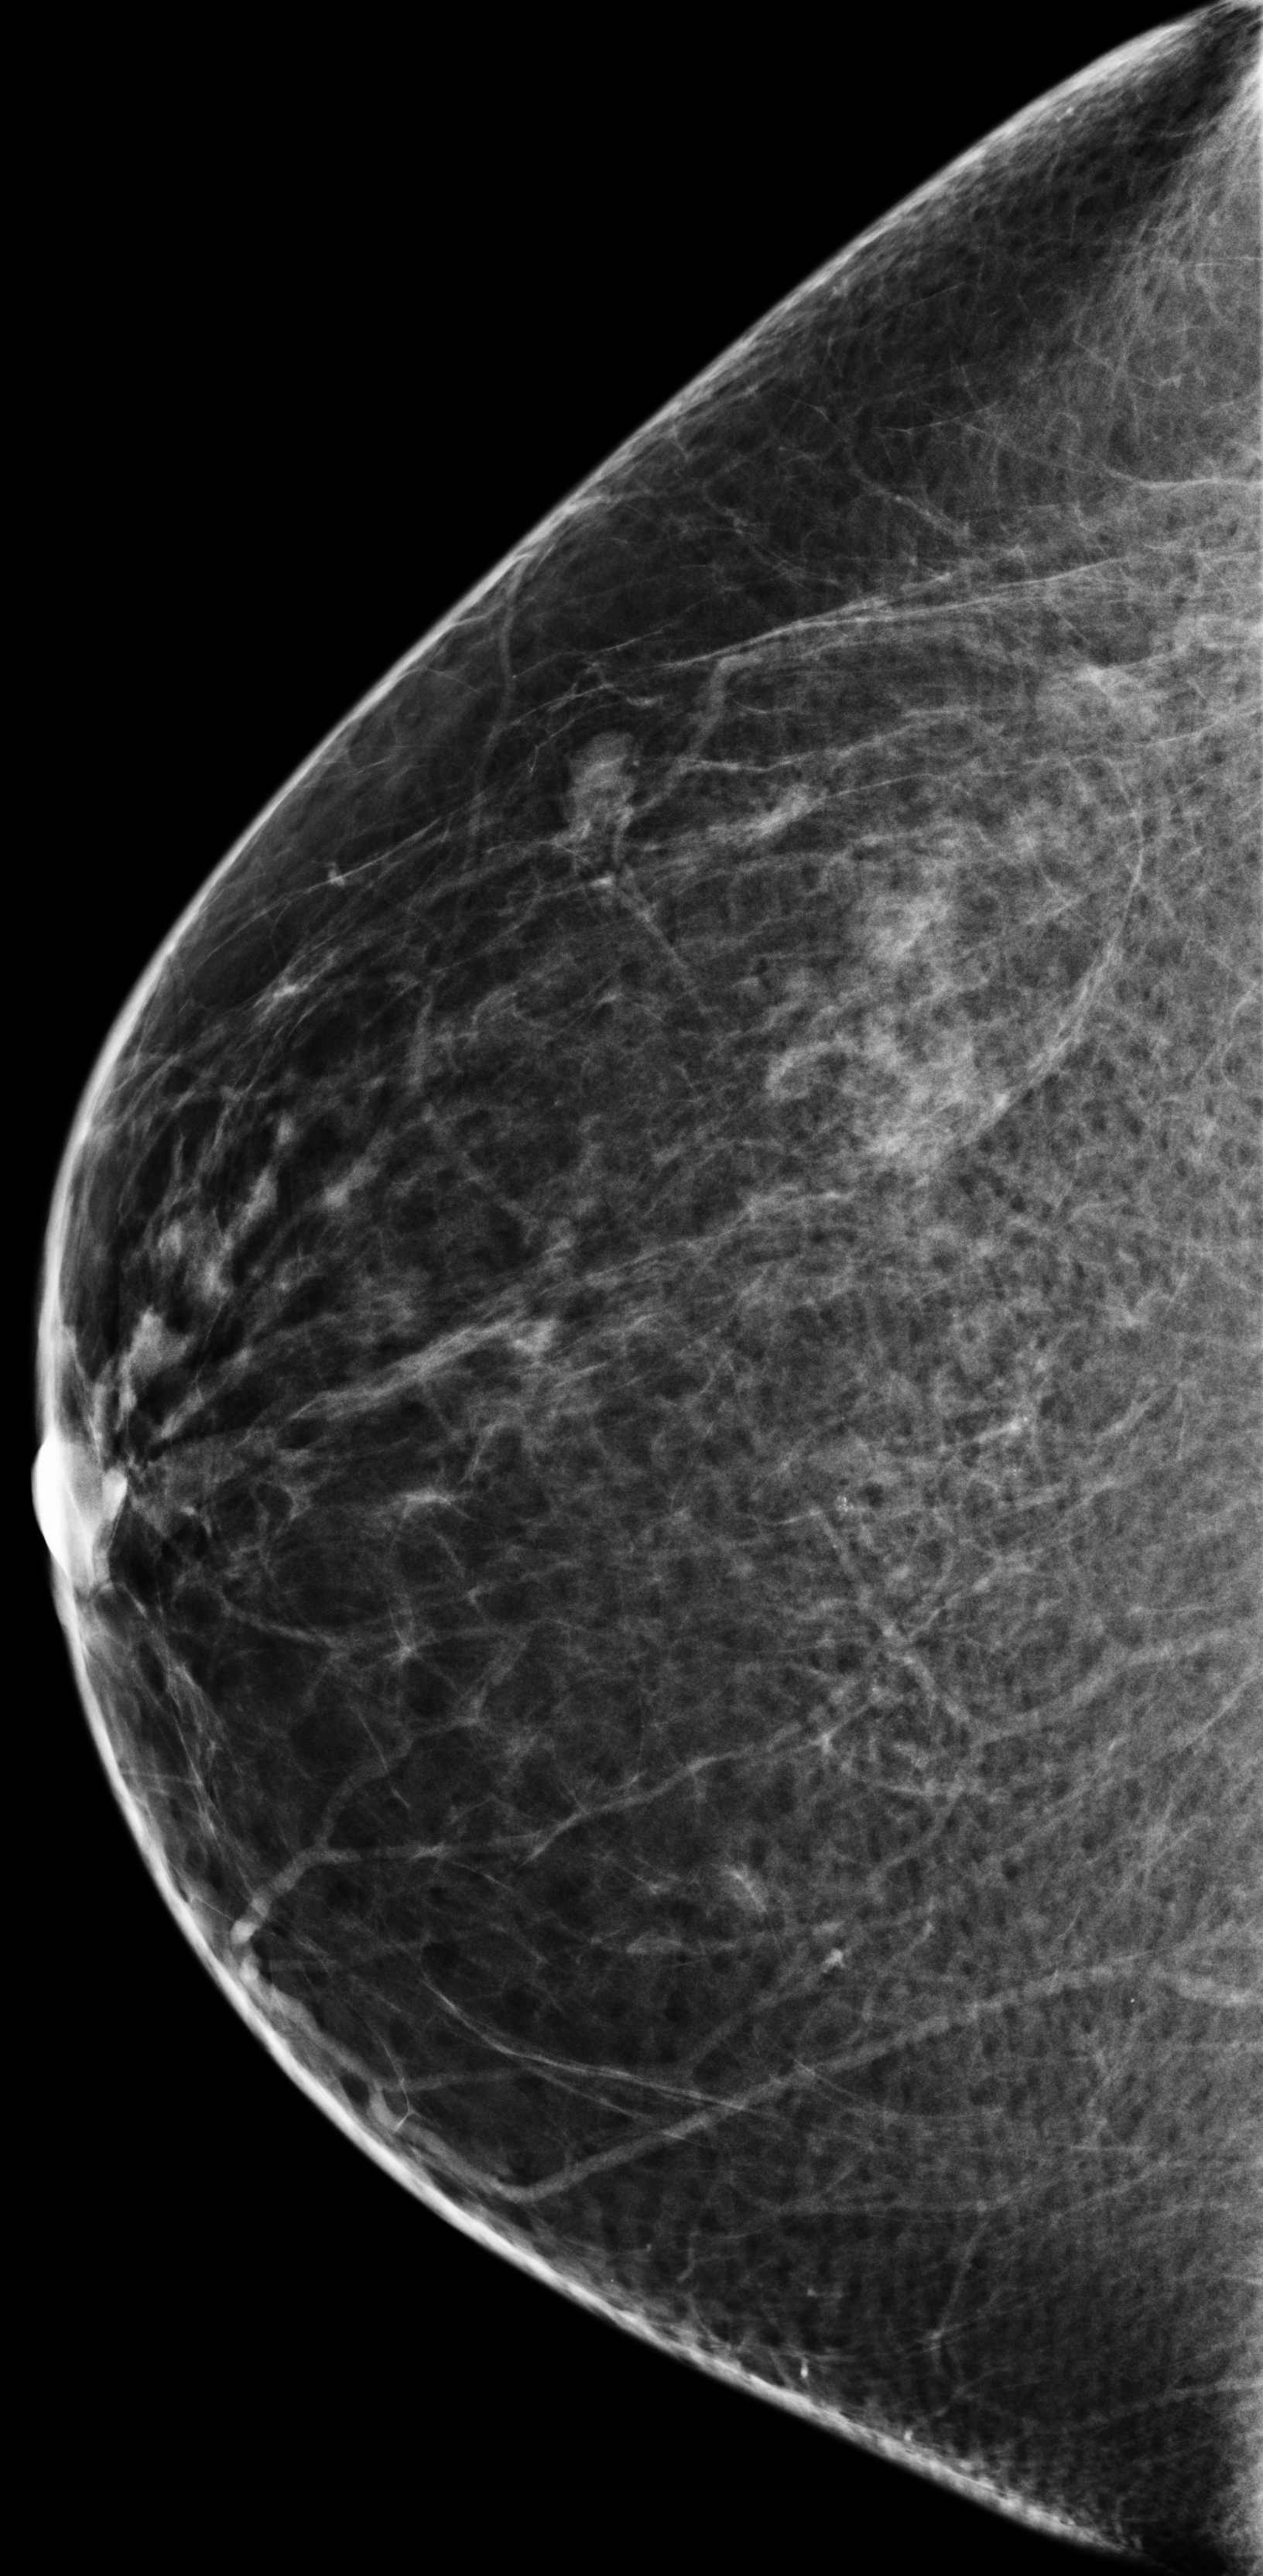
Right CC mammogram.
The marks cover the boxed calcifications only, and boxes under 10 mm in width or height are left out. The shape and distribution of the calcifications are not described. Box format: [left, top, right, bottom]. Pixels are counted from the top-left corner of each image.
Marked microcalcifications in image 1: [811, 1365, 1061, 1533]
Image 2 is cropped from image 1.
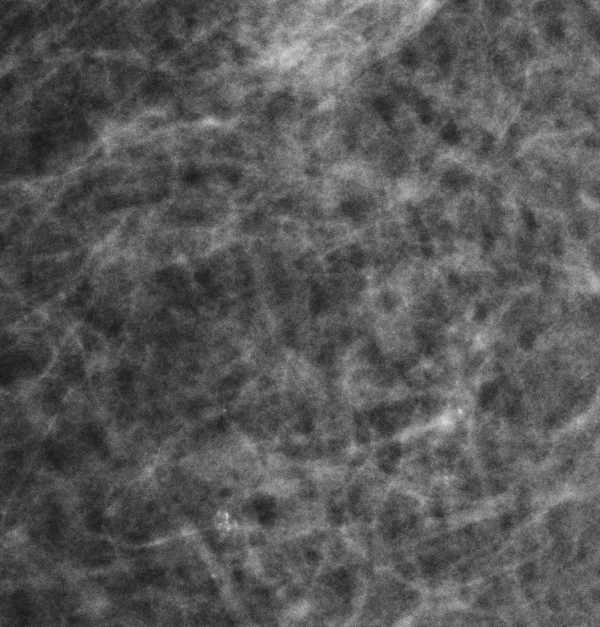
Marked microcalcifications in image 2: [183, 342, 506, 559]